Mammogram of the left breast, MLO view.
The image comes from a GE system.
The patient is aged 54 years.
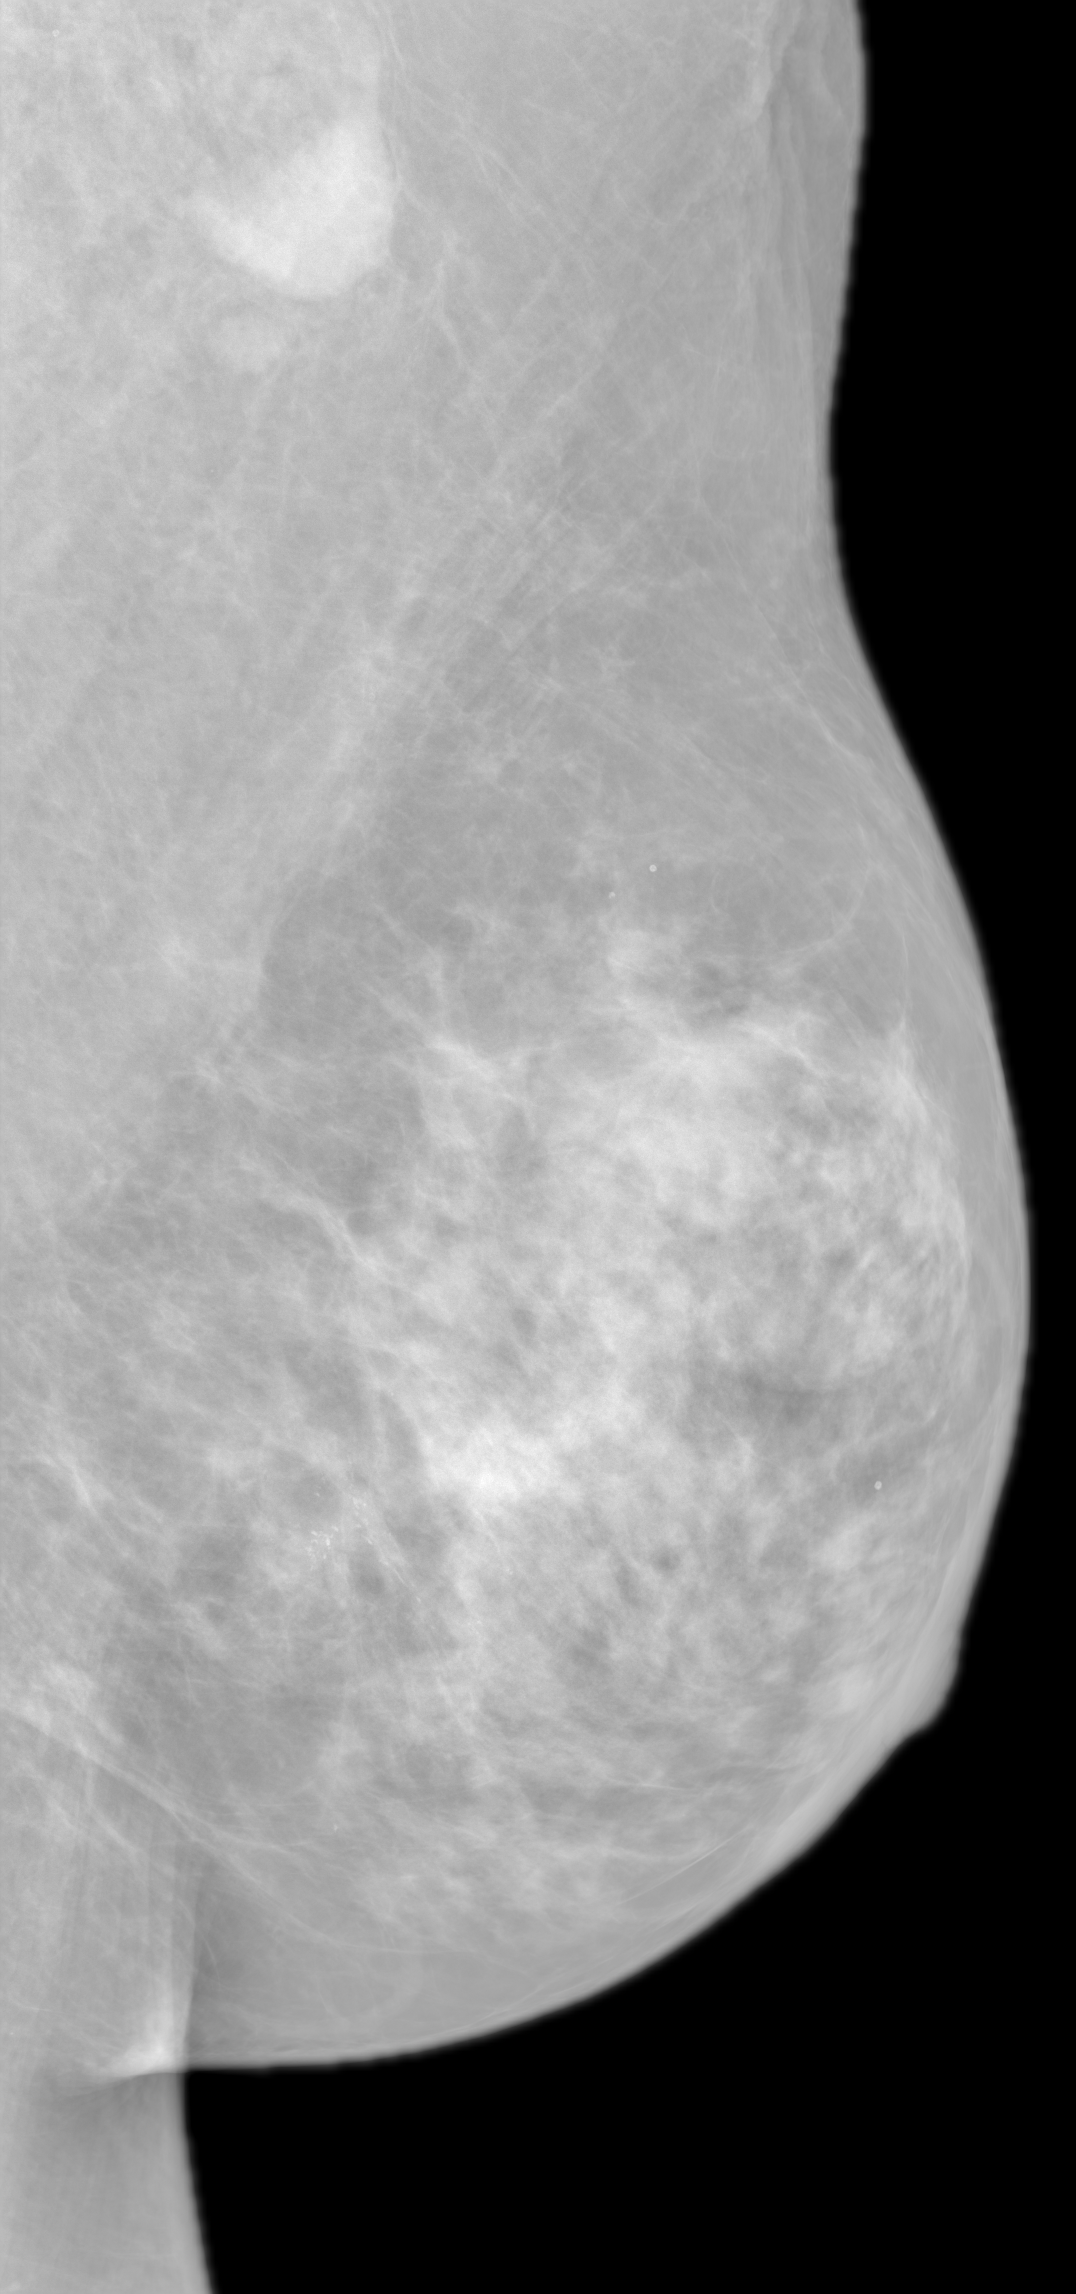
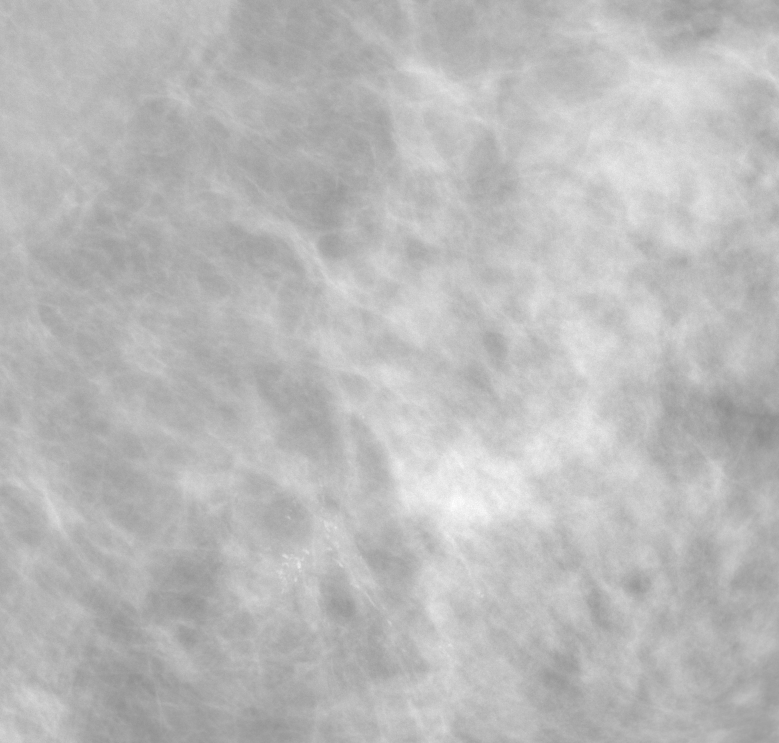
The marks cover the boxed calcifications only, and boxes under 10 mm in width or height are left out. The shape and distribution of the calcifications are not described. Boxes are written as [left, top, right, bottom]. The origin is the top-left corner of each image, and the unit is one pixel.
Calcifications are marked in image 1 (one box): [288, 1368, 687, 1589].
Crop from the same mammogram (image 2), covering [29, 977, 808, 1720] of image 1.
Calcifications are marked in image 2 (one box): [259, 391, 658, 612].